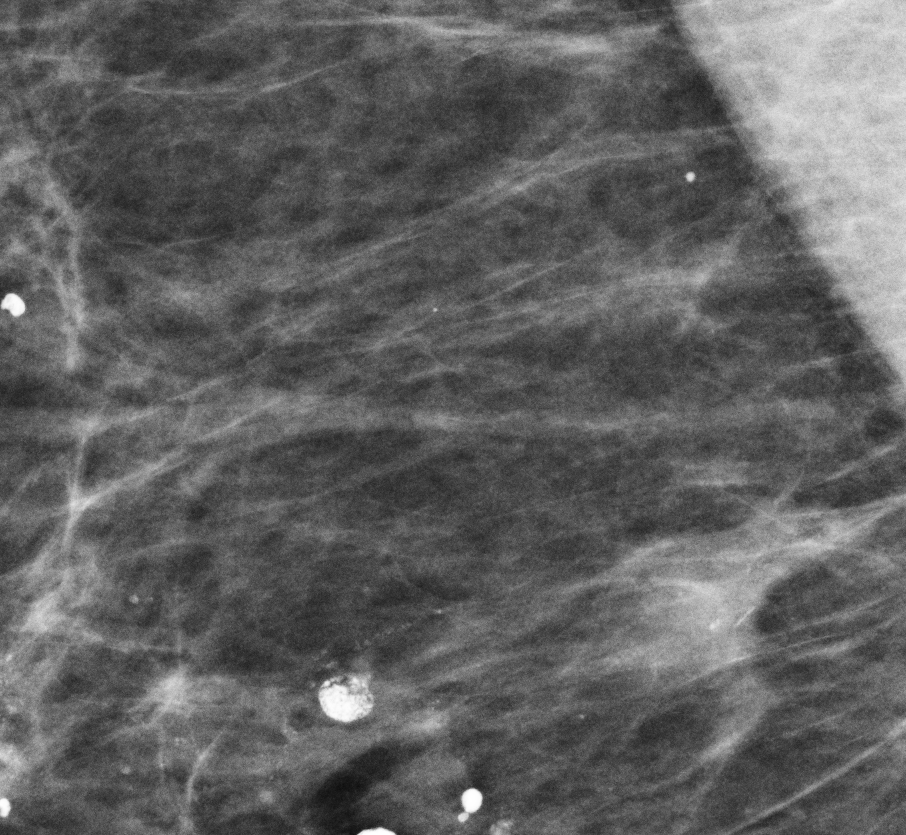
Close-up crop from a mammogram.
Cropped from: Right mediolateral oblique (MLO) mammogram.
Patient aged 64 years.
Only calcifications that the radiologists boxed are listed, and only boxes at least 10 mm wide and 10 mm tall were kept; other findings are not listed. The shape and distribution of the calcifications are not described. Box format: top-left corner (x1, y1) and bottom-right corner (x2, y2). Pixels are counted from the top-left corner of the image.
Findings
Microcalcifications are marked (one box): (x1=567, y1=480, x2=823, y2=781).